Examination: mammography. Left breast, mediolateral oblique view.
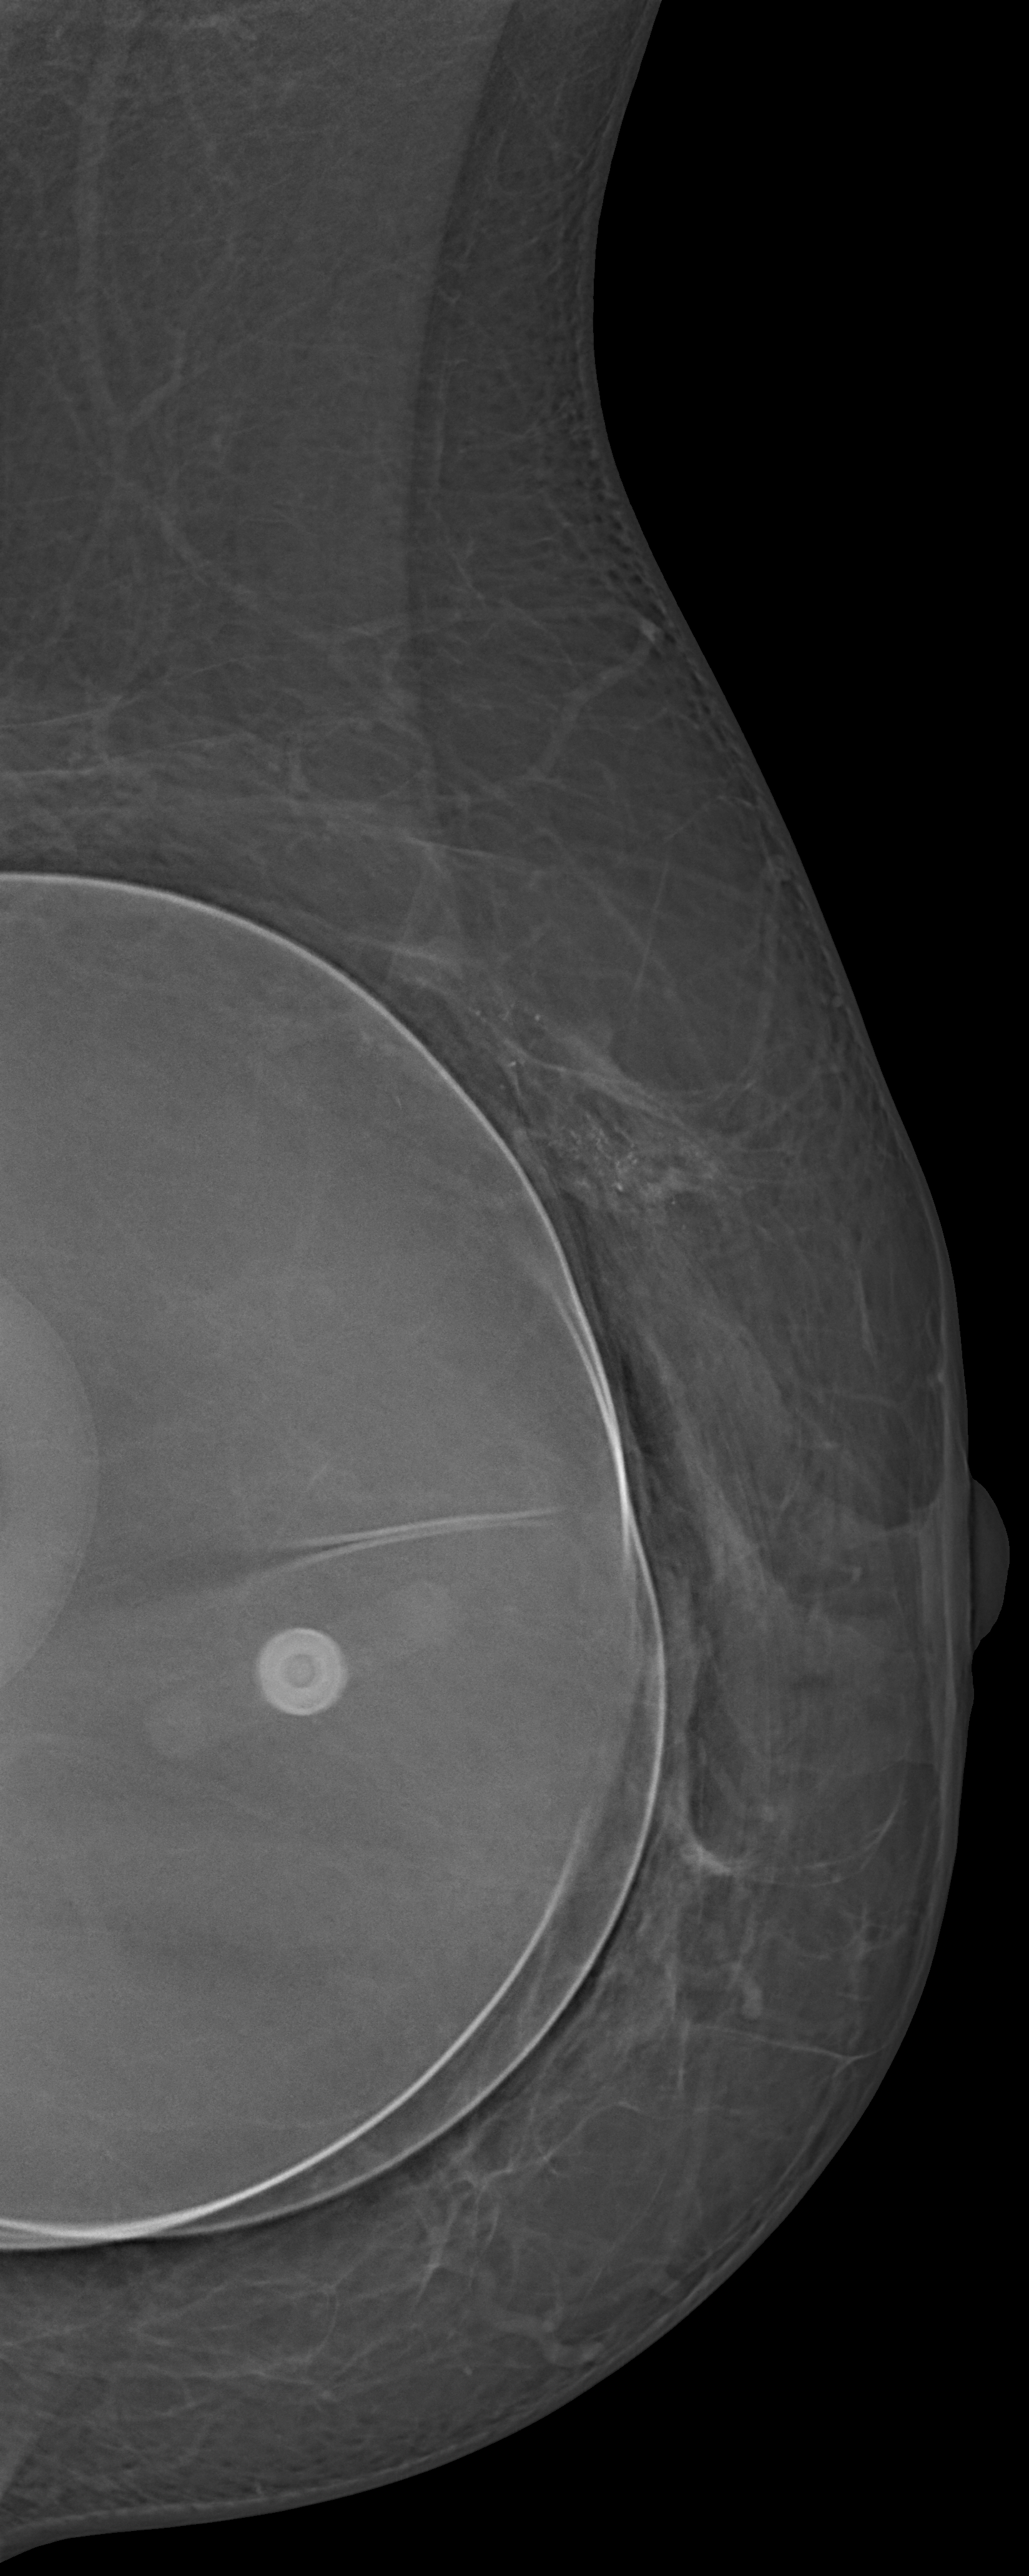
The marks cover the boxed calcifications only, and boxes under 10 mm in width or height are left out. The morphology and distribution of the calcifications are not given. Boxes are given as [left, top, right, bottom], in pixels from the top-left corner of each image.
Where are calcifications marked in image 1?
The radiologists marked microcalcifications in image 1: [445, 991, 694, 1246].
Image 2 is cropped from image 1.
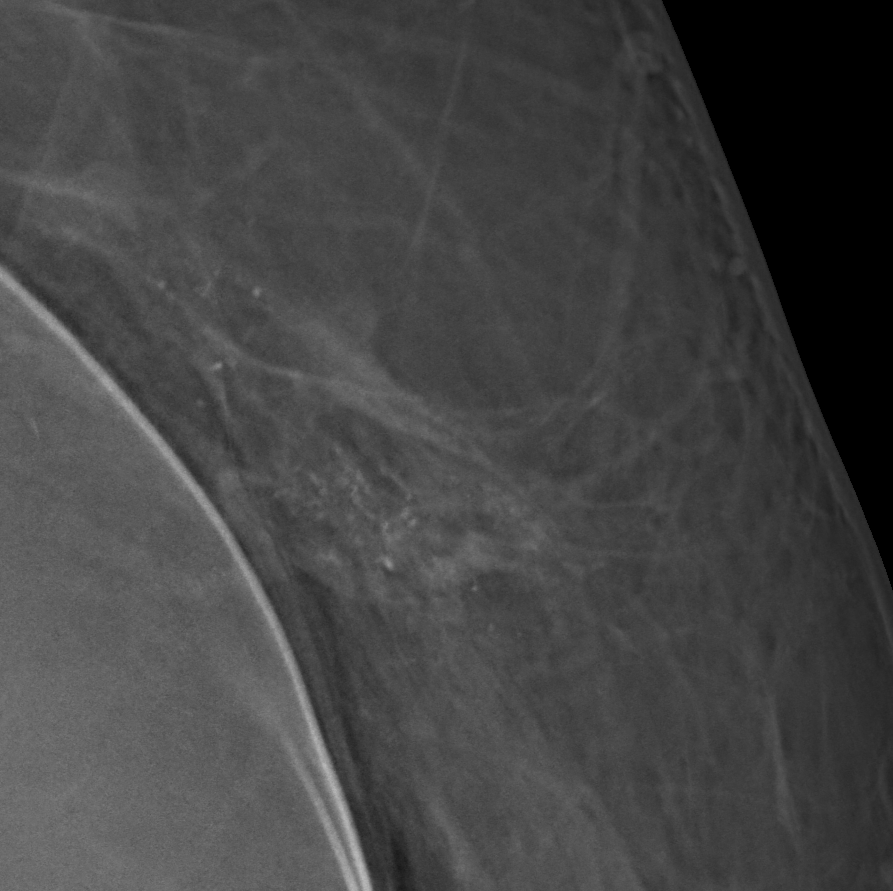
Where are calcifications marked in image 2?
The radiologists marked microcalcifications in image 2: [109, 250, 507, 658].